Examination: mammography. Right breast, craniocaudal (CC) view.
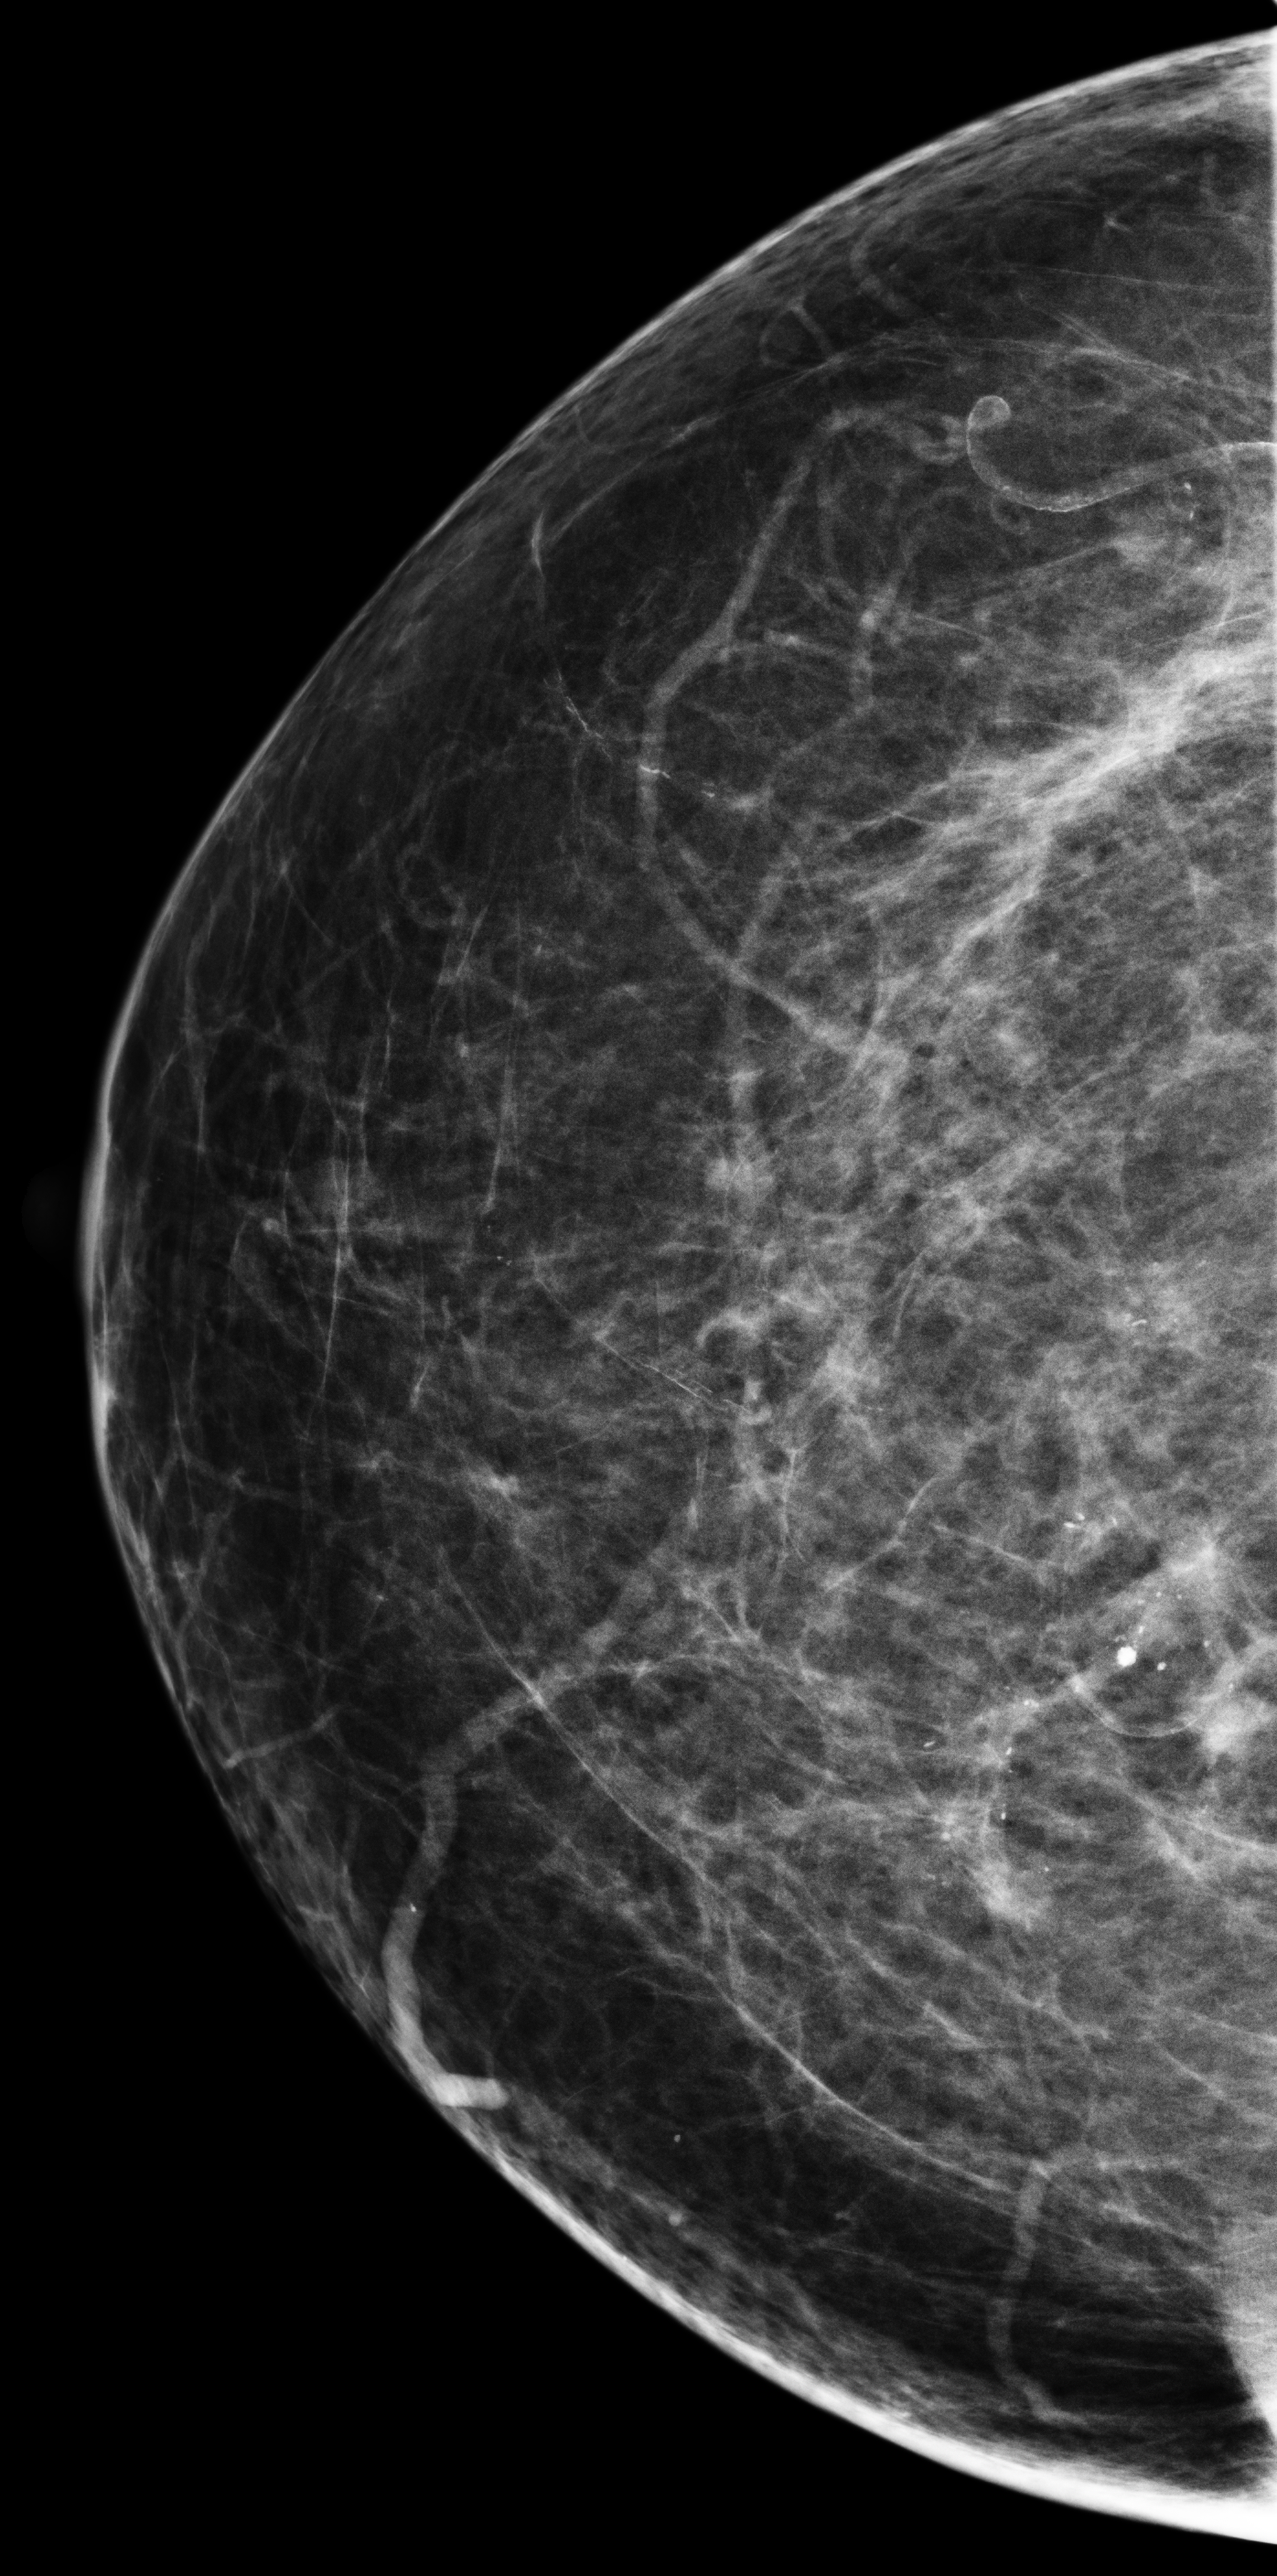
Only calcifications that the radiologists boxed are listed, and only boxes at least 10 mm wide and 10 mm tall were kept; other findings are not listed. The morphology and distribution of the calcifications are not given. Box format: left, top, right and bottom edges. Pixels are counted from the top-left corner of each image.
Marked microcalcifications in image 1: {"left": 530, "top": 651, "right": 787, "bottom": 875}
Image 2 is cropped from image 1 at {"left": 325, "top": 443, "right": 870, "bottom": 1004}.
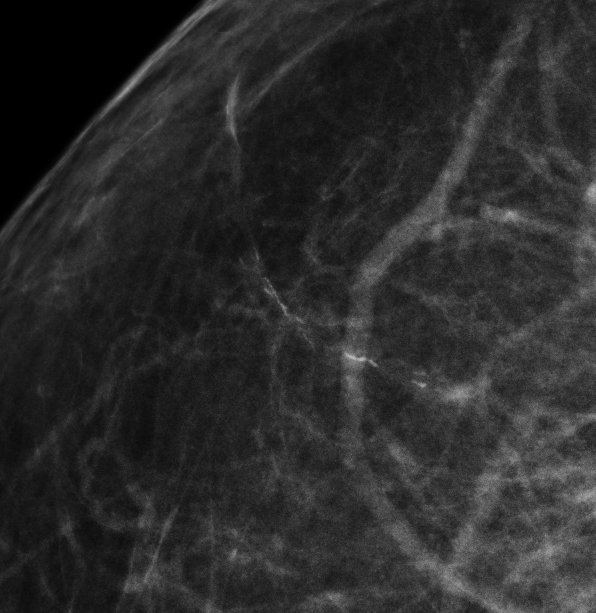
Marked microcalcifications in image 2: {"left": 224, "top": 228, "right": 505, "bottom": 473}